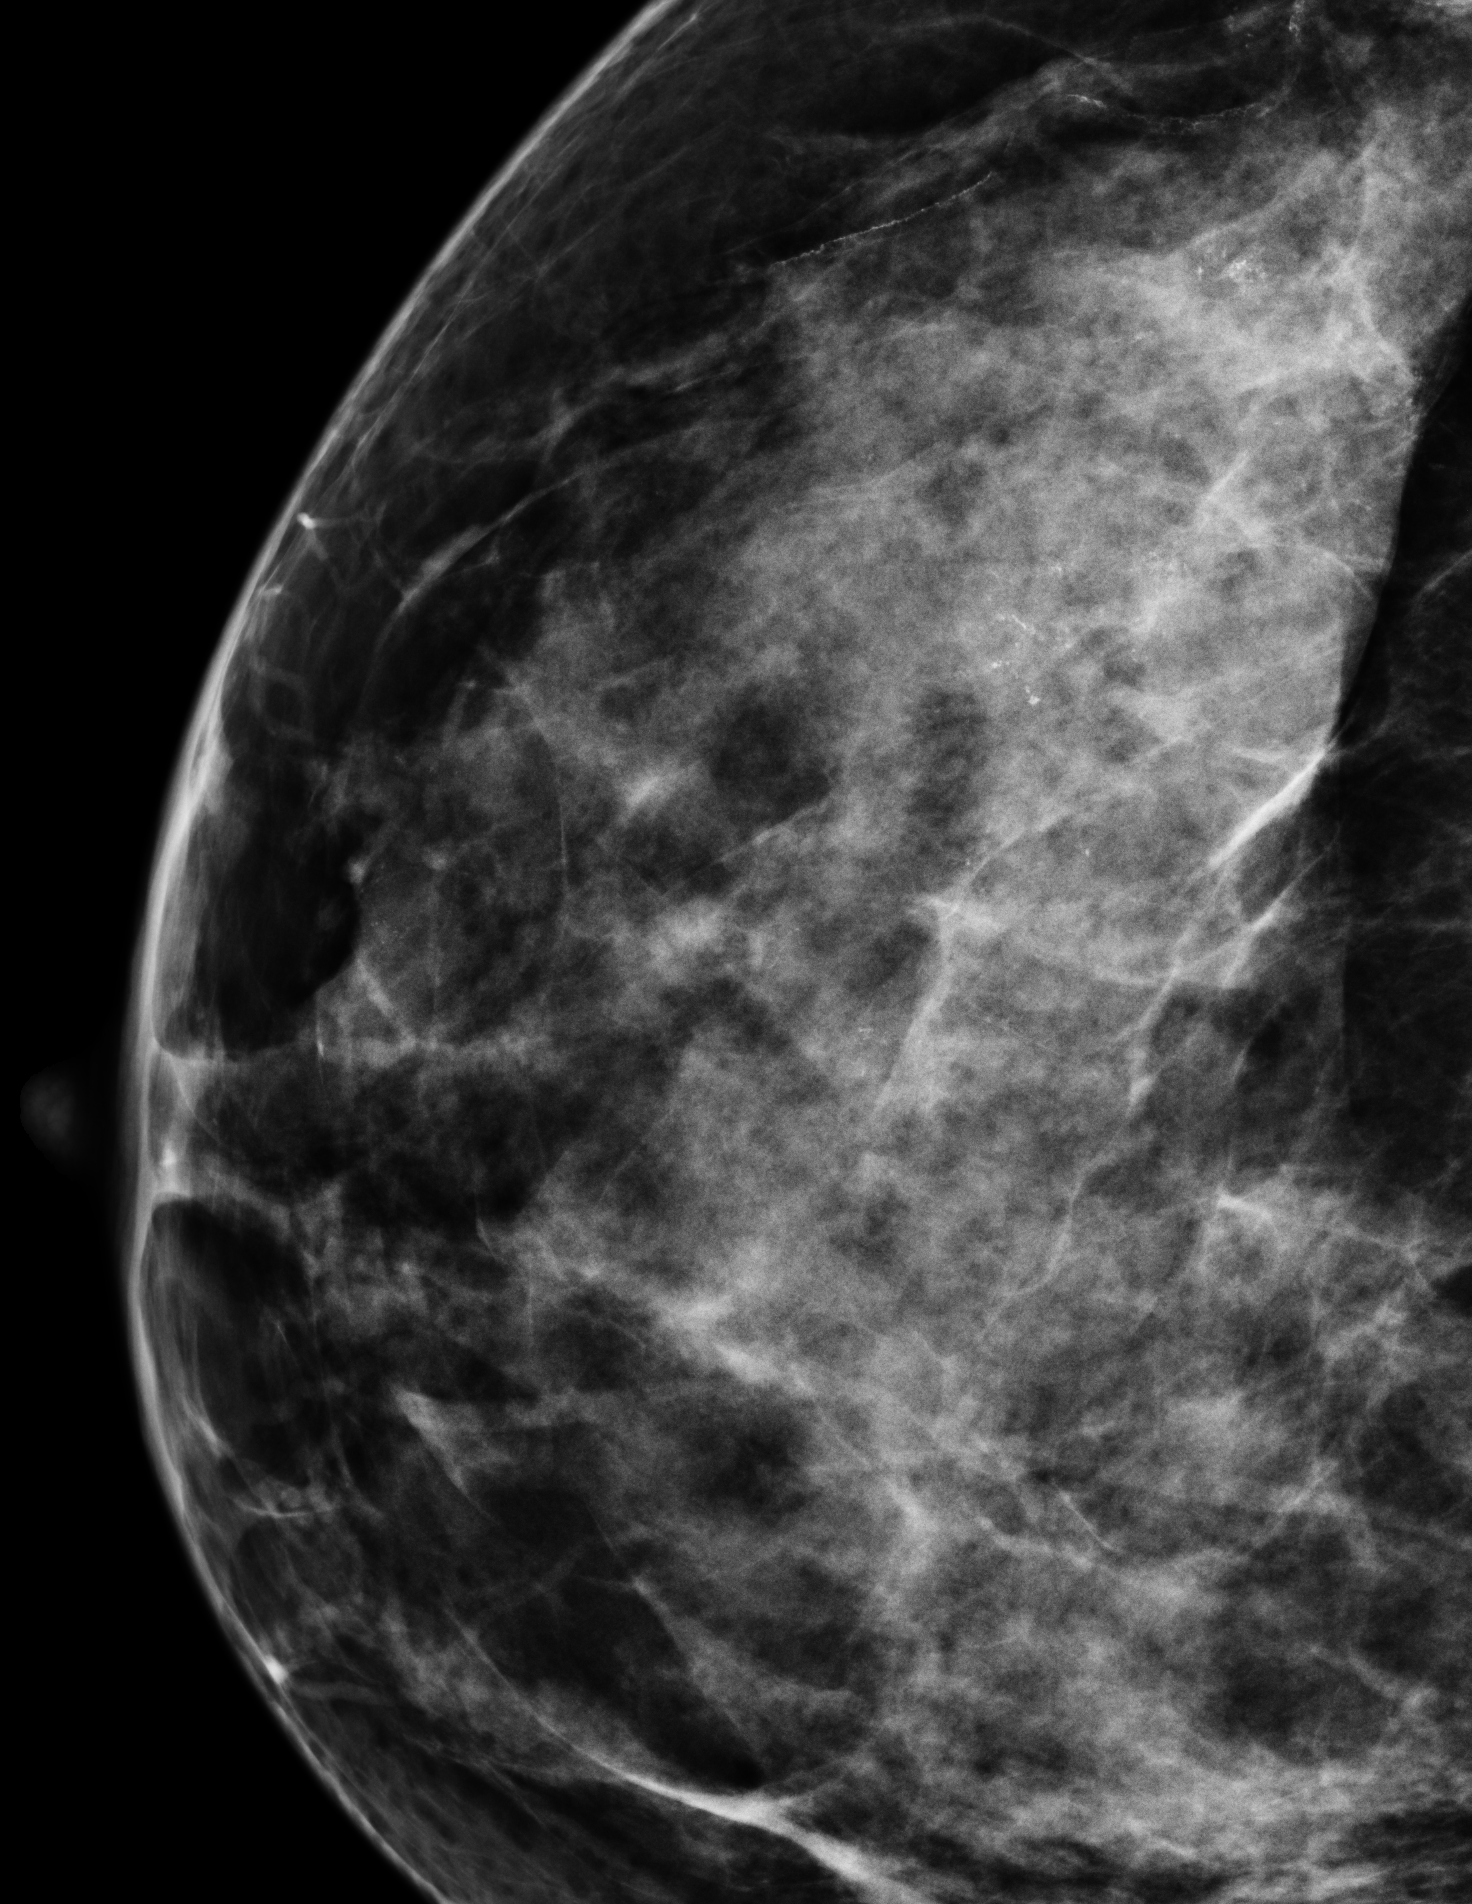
Cropped detail of a digital mammogram.
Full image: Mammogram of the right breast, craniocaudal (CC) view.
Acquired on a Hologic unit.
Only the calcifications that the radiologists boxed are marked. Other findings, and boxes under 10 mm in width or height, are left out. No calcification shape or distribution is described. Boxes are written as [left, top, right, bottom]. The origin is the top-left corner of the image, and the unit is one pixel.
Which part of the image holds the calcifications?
In the image, one box marks calcifications, at [908, 210, 1421, 929].